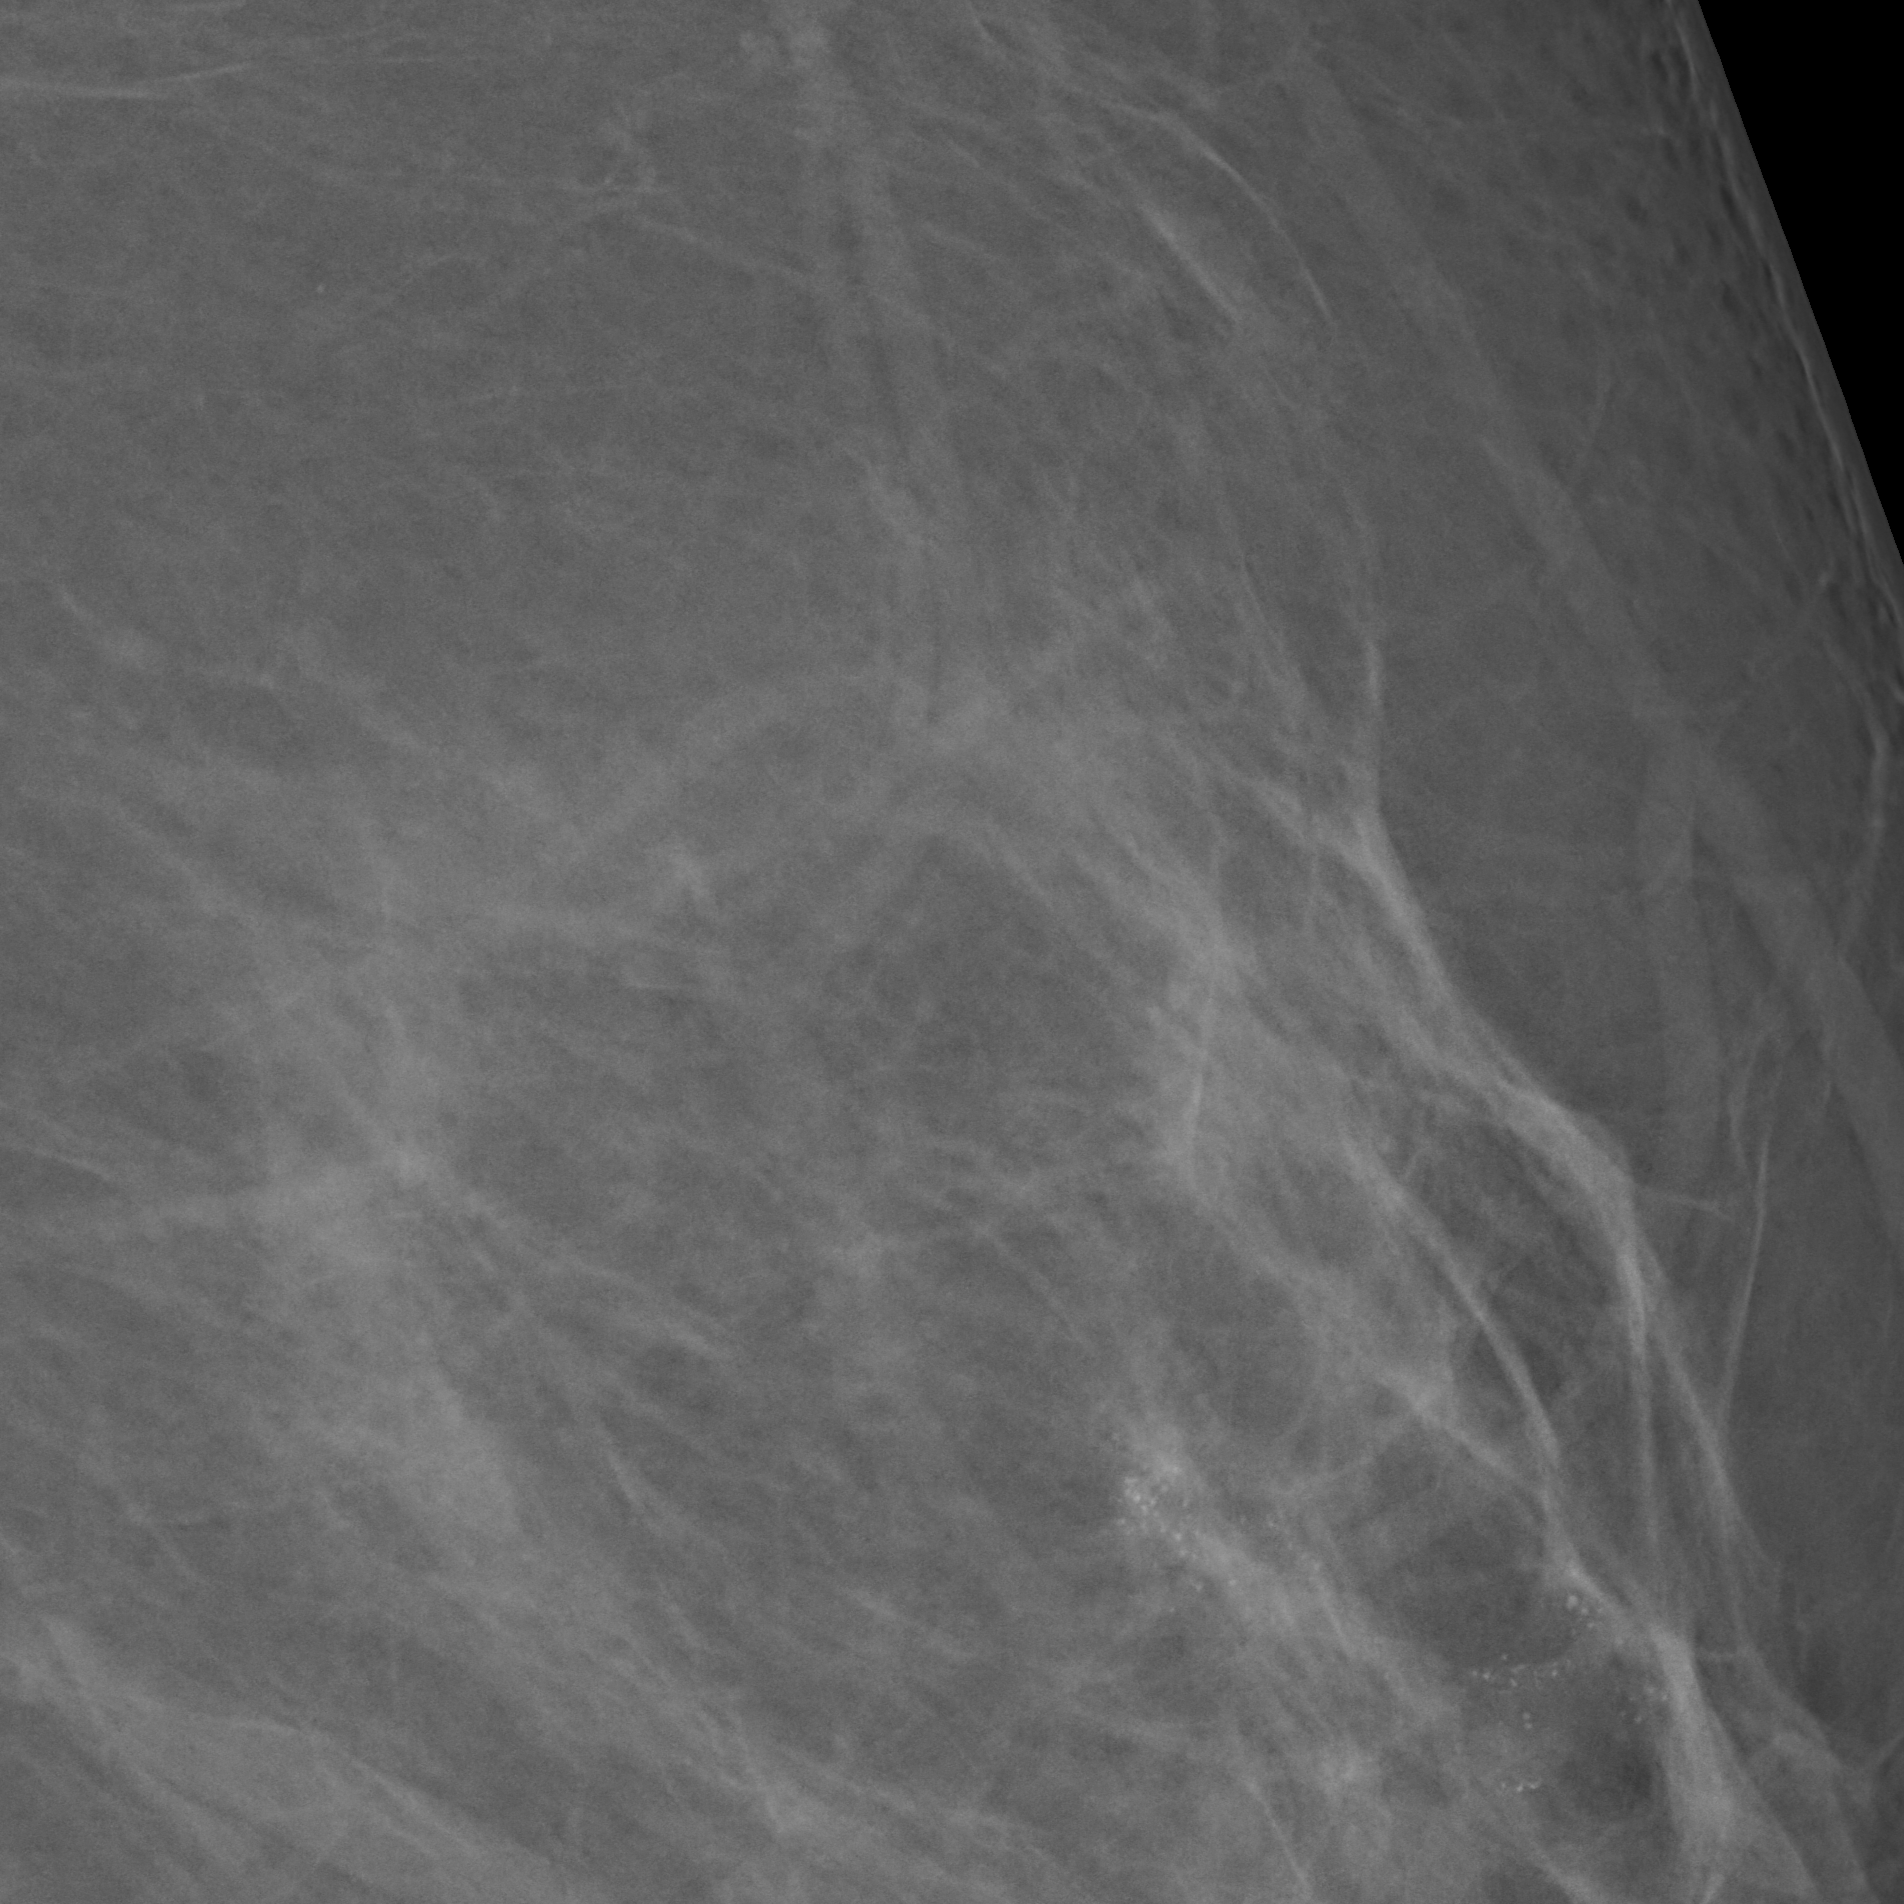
Part of a mammogram, cropped from the full view.
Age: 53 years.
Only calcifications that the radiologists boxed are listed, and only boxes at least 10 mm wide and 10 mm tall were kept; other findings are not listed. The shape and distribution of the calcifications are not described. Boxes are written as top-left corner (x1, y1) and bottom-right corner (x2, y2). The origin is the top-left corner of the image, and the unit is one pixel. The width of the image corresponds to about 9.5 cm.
{"finding": "microcalcifications", "boxes": [{"x1": 1074, "y1": 1383, "x2": 1690, "y2": 1825}], "box_sizes": ["31 x 22 mm"]}